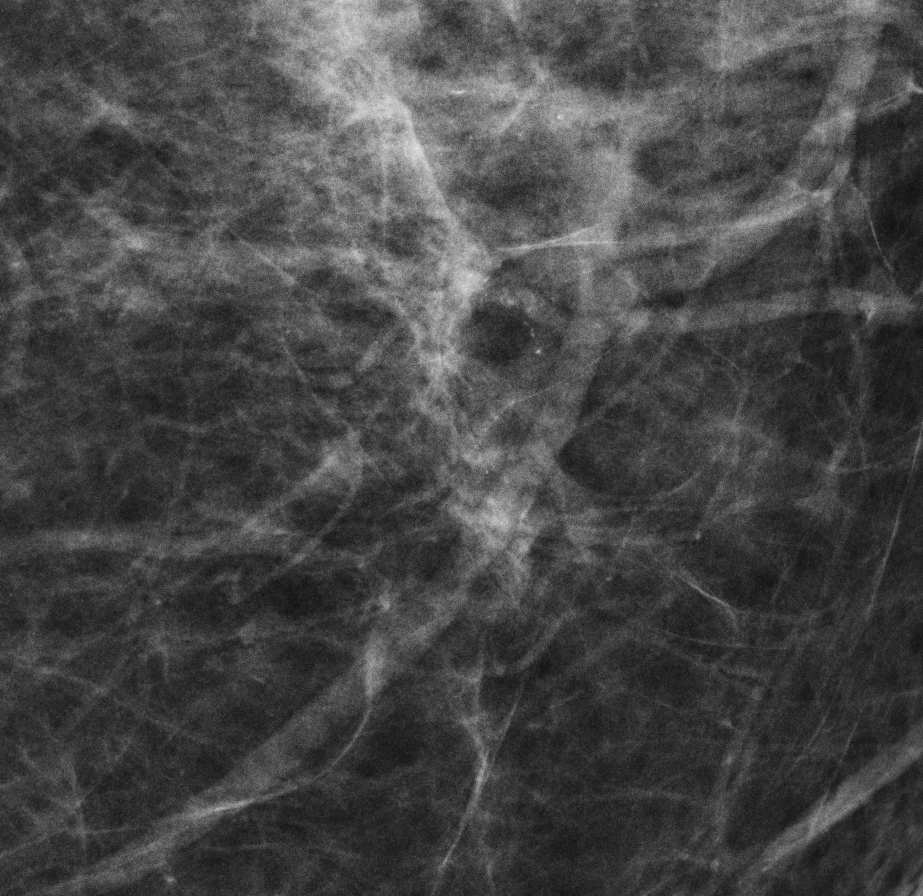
Part of a mammogram, cropped from the full view.
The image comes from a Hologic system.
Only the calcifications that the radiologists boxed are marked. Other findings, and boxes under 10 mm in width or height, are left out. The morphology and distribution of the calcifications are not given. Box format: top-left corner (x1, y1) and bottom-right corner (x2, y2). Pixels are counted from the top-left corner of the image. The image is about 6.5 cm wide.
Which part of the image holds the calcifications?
Calcifications are marked (one box): (x1=417, y1=212, x2=584, y2=403).
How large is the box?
The box measures about 12 x 13 mm (width x height).